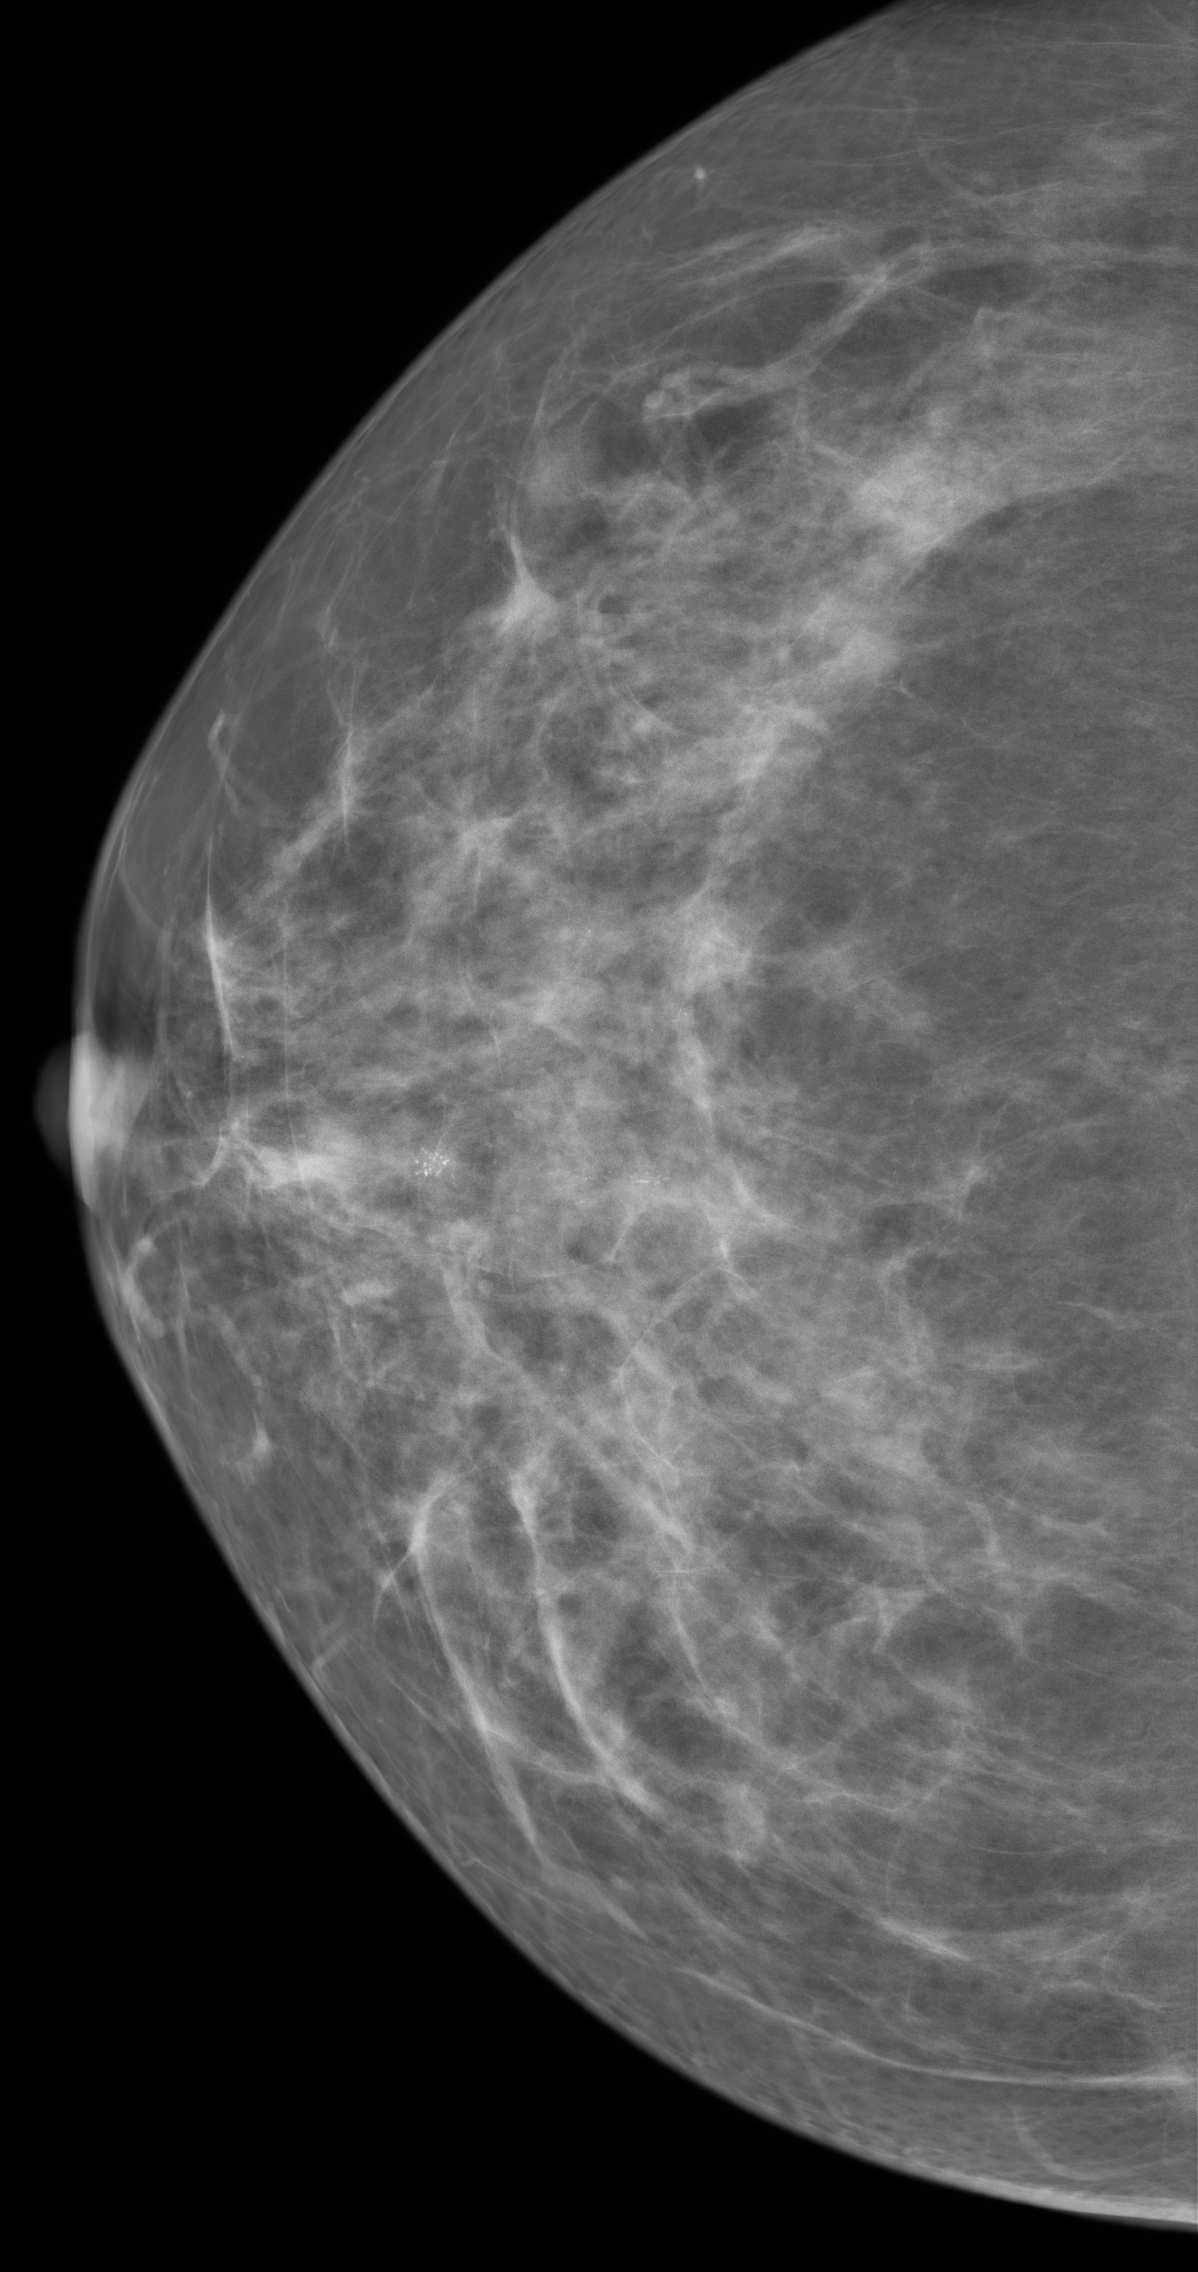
Right craniocaudal mammogram.
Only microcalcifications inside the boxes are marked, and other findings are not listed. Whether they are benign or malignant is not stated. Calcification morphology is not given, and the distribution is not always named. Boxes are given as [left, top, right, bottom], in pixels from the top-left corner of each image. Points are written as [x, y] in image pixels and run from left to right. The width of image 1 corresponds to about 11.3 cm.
{"image": 1, "finding": "microcalcifications", "boxes": [[389, 1109, 680, 1224]], "box_sizes": ["27 x 11 mm"]}
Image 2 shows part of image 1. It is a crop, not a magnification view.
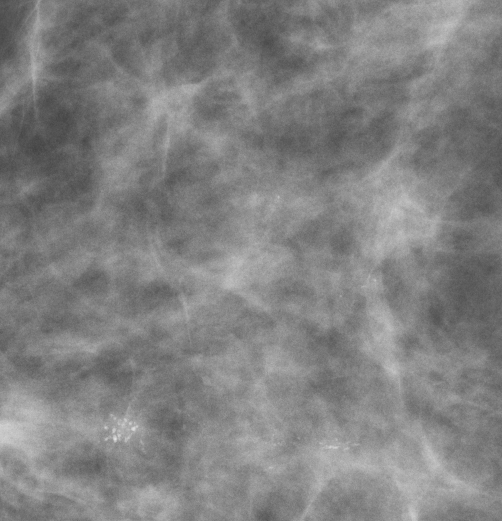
{"image": 2, "finding": "microcalcifications", "boxes": [[78, 375, 369, 490]], "calcification_count": 19, "calcifications": [[105, 427], [105, 439], [111, 415], [114, 418], [114, 429], [115, 438], [125, 420], [127, 438], [130, 423], [133, 428], [141, 442], [270, 467], [274, 444], [298, 437], [321, 443], [335, 447], [336, 439], [346, 448], [356, 444]]}